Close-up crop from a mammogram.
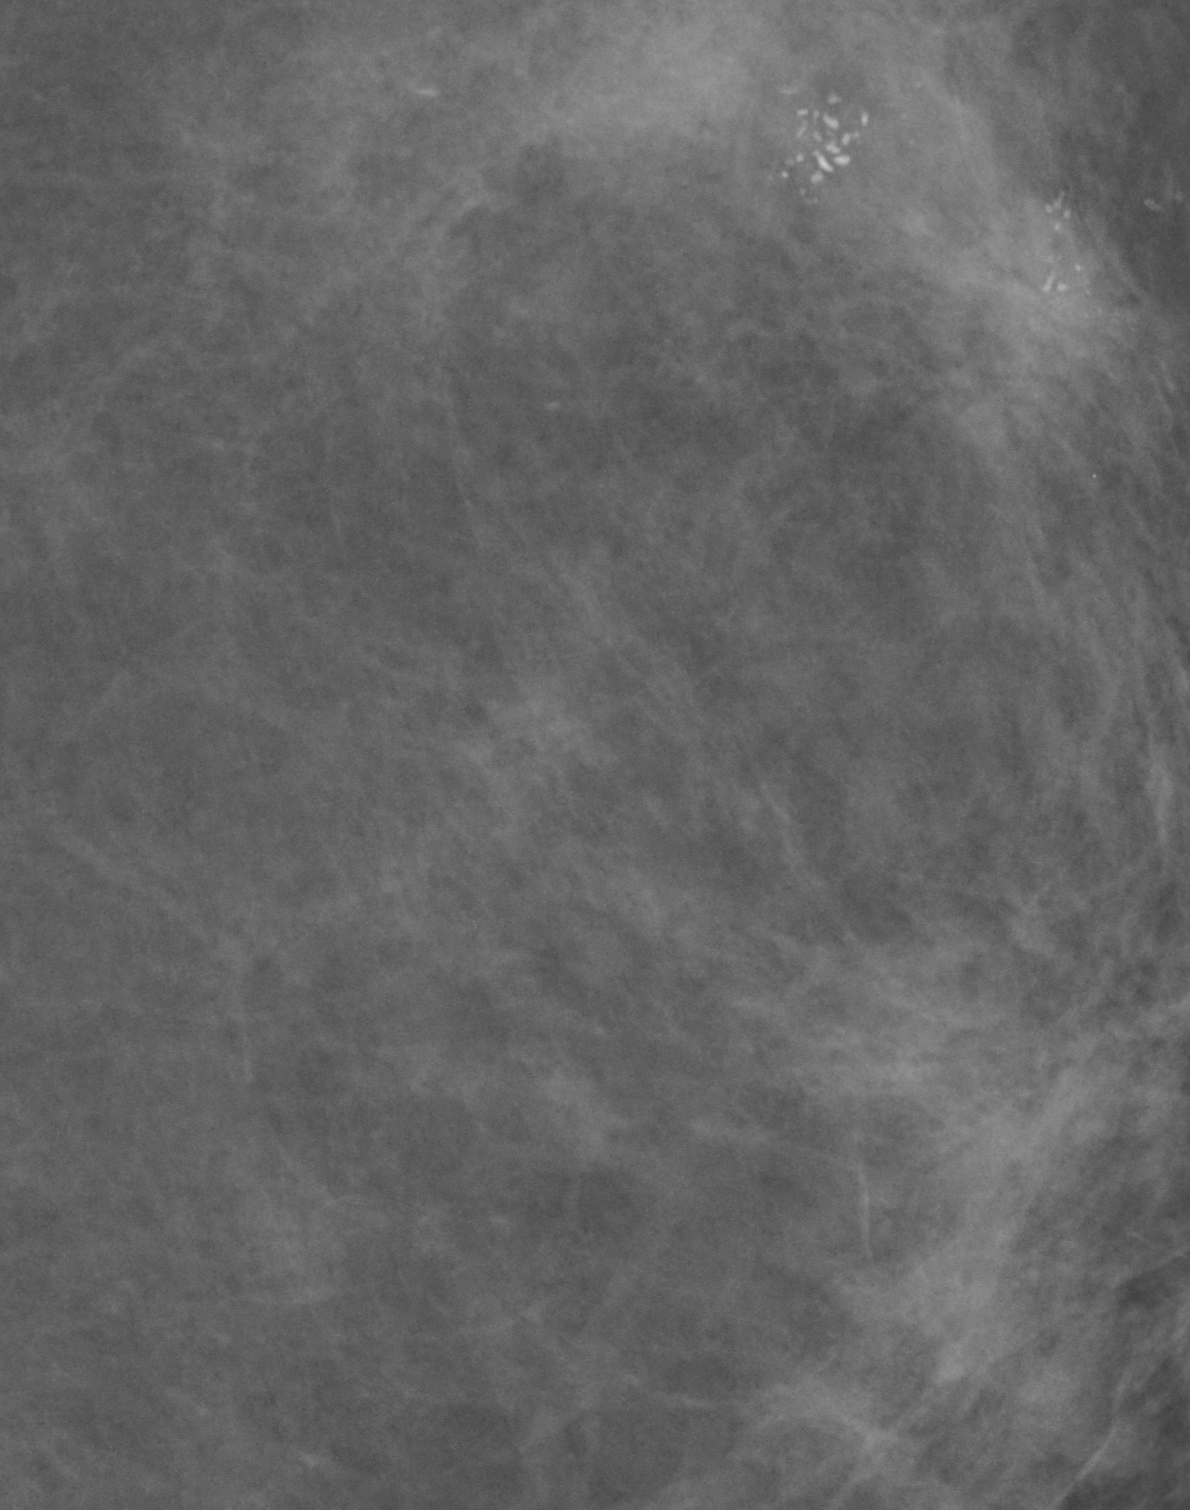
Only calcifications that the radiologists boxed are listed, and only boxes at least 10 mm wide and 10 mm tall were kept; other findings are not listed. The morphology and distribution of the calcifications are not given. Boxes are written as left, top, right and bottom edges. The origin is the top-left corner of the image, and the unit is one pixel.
Marked calcifications: (left=776, top=61, right=1138, bottom=351)